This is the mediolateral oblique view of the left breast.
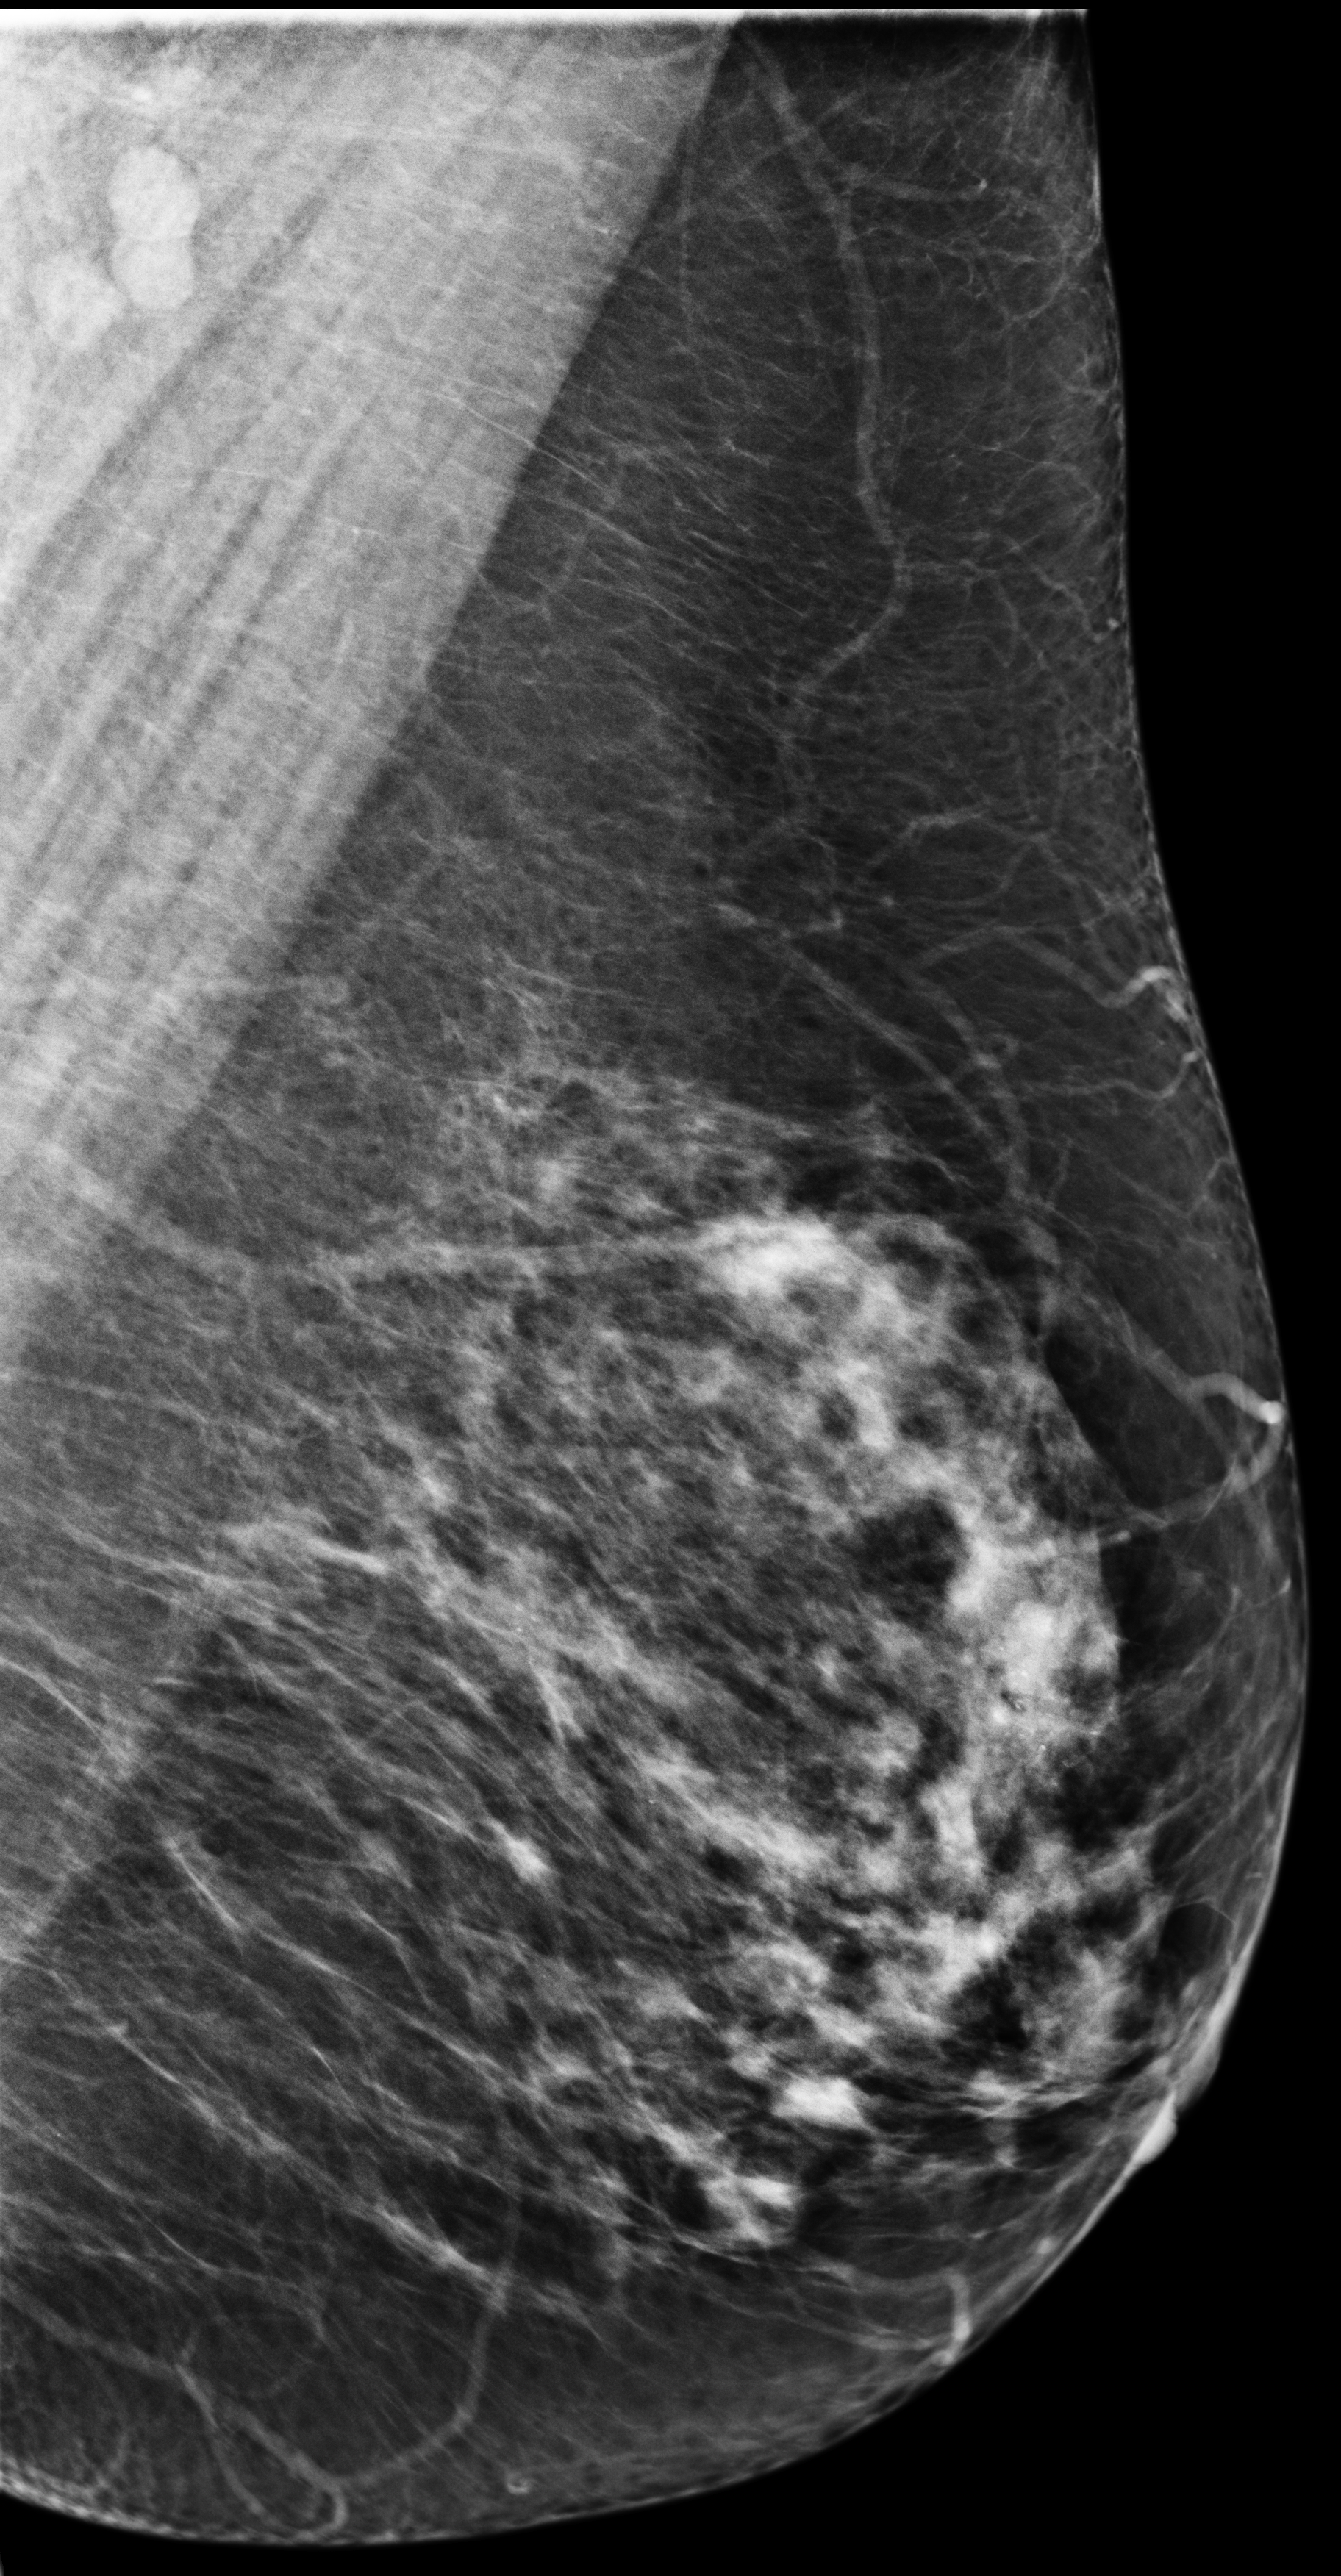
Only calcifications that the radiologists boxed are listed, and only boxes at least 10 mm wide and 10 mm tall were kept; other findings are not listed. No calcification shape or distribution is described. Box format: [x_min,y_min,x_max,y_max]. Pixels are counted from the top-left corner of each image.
In image 1, one box marks calcifications, at [471,1550,1142,1849].
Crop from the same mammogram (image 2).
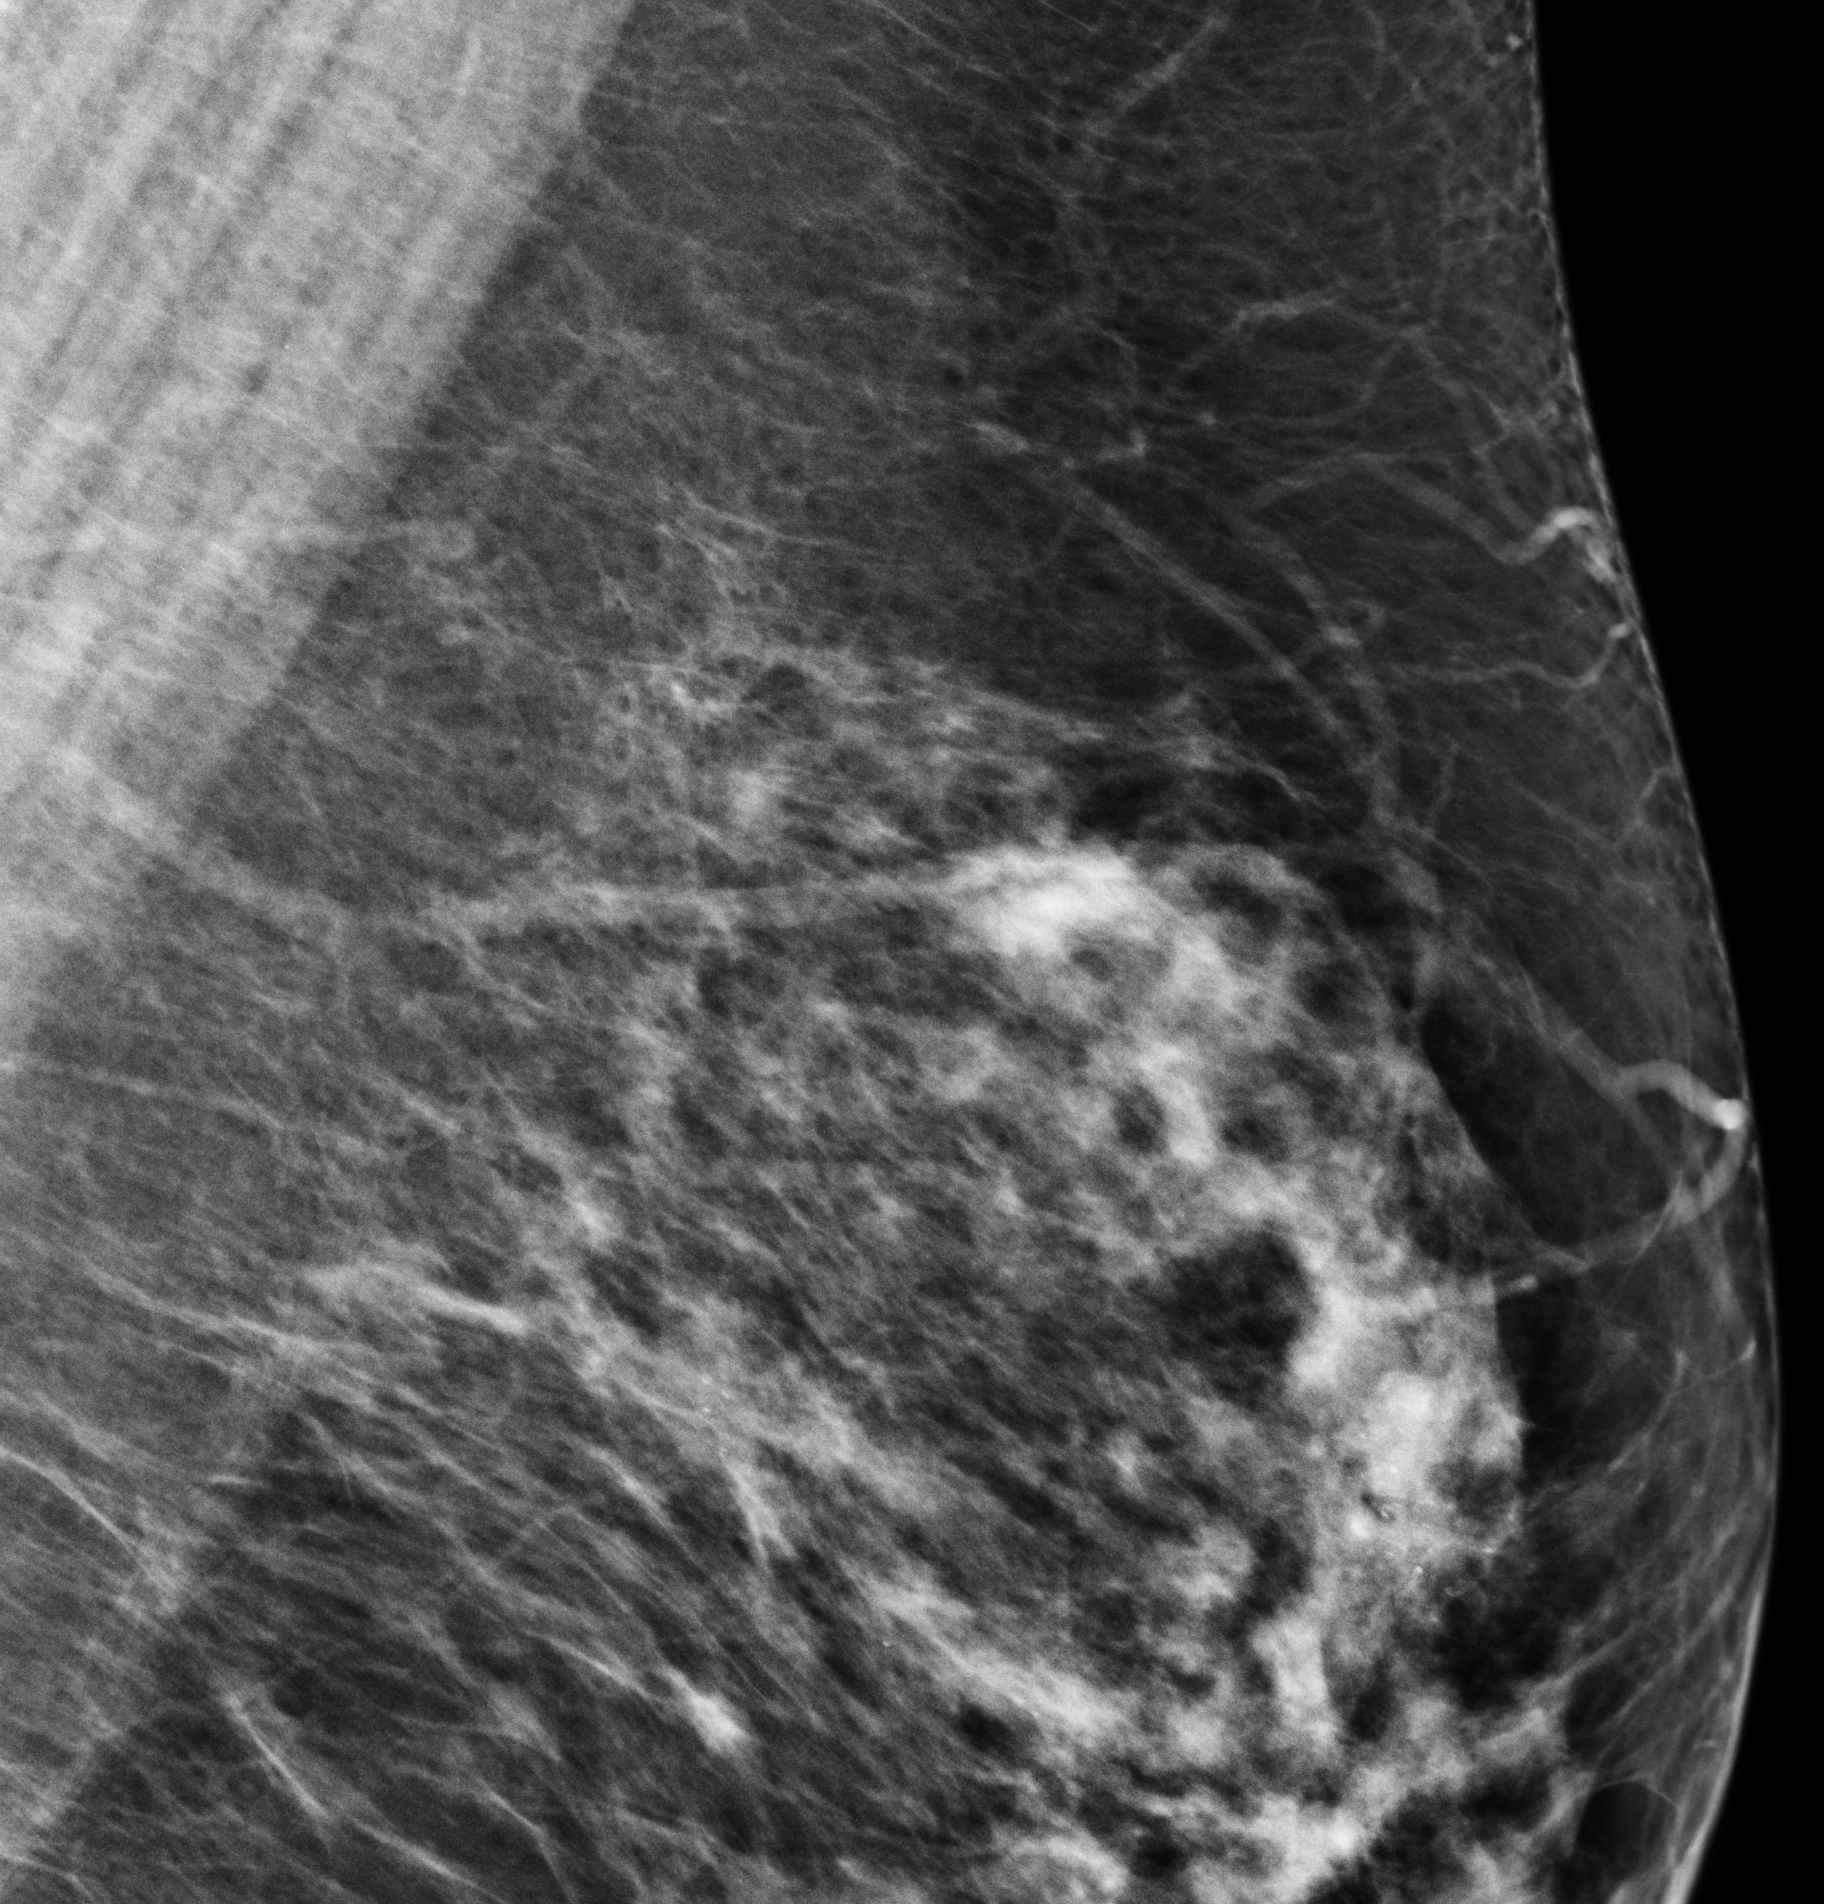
Calcifications are marked in image 2 (one box): [641,1302,1553,1708].